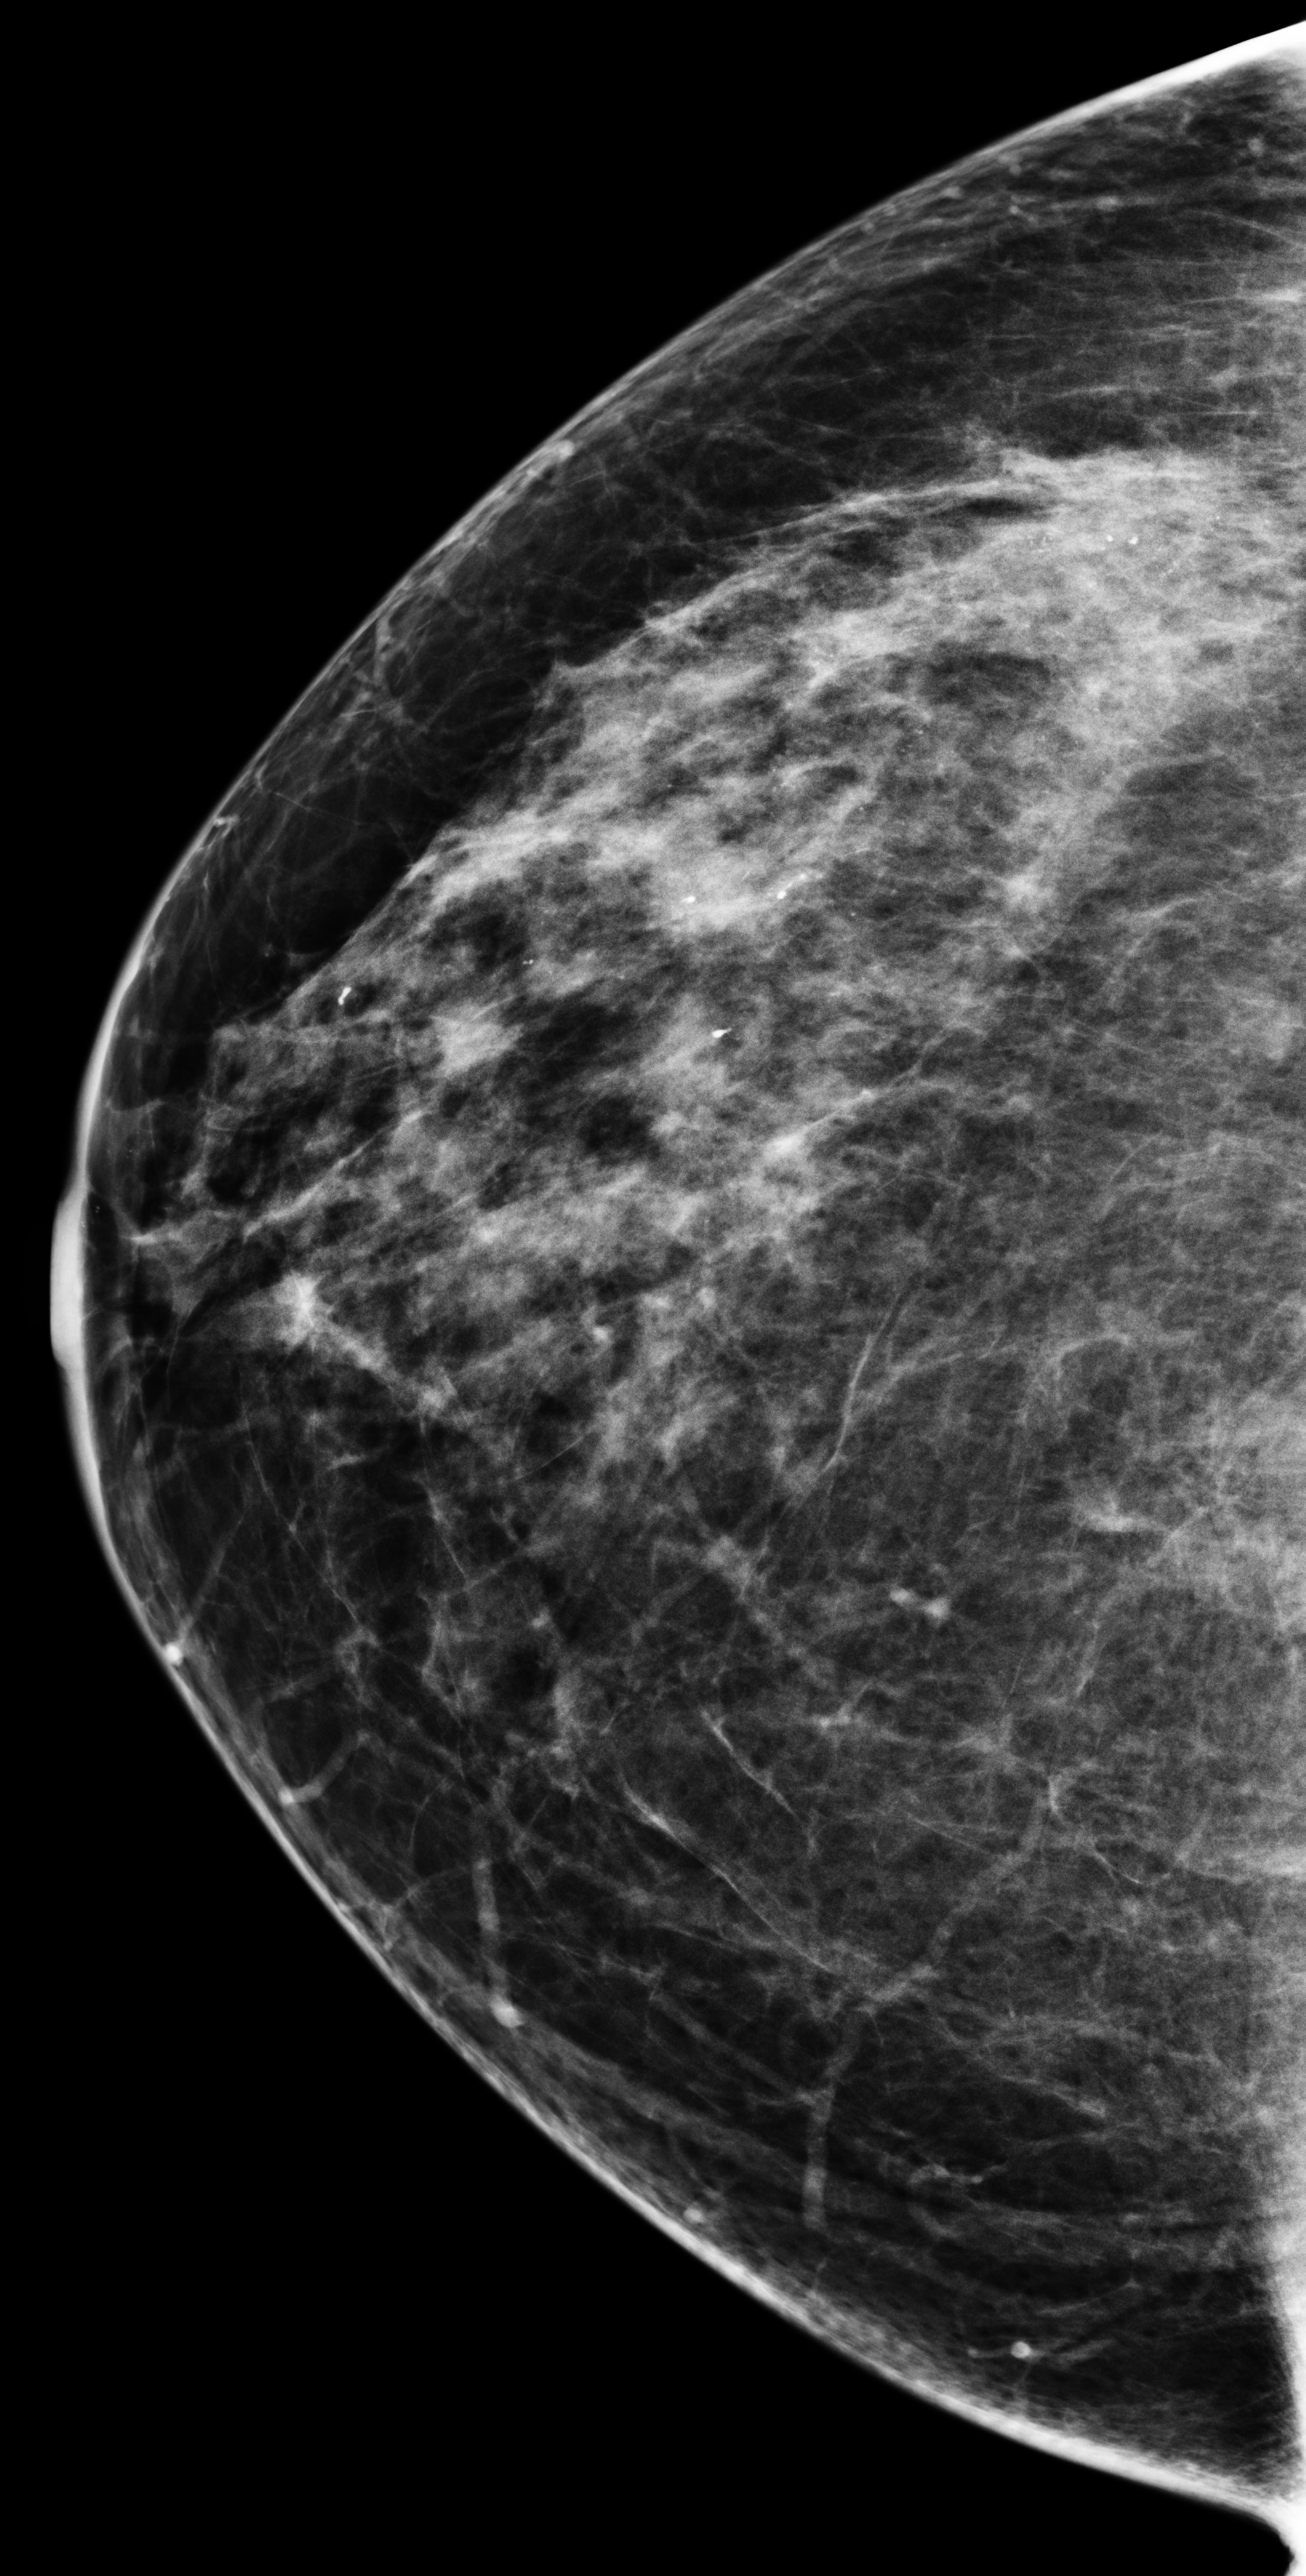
Right craniocaudal (CC) mammogram.
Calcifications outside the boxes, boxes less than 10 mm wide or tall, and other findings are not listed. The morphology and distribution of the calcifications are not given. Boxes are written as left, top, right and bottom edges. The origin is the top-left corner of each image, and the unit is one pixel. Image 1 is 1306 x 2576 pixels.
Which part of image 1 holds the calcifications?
Marked in image 1: microcalcifications, at (left=682, top=478, right=1278, bottom=1034).
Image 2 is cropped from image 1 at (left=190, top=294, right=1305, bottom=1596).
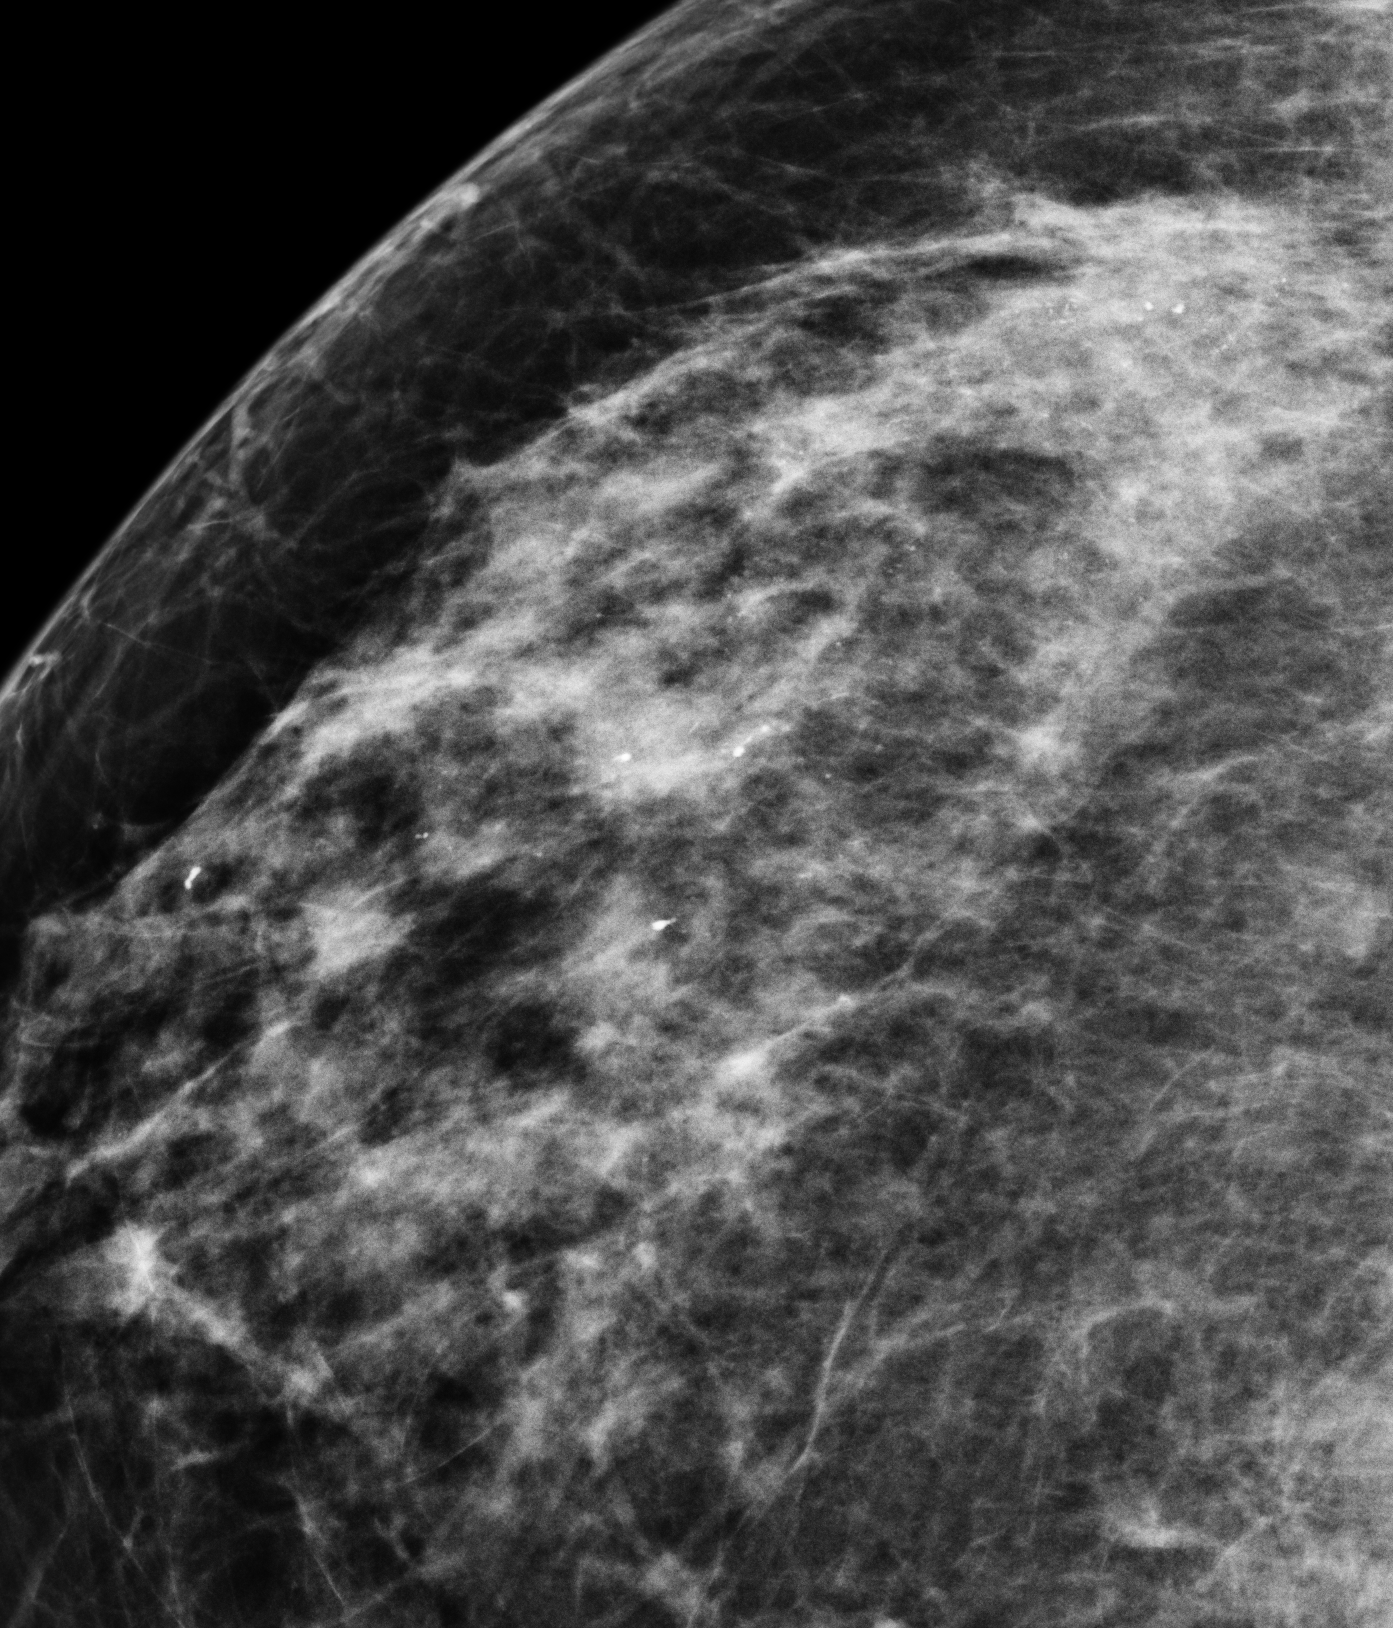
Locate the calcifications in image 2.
The marked calcifications lie within (left=614, top=231, right=1359, bottom=925) in image 2.